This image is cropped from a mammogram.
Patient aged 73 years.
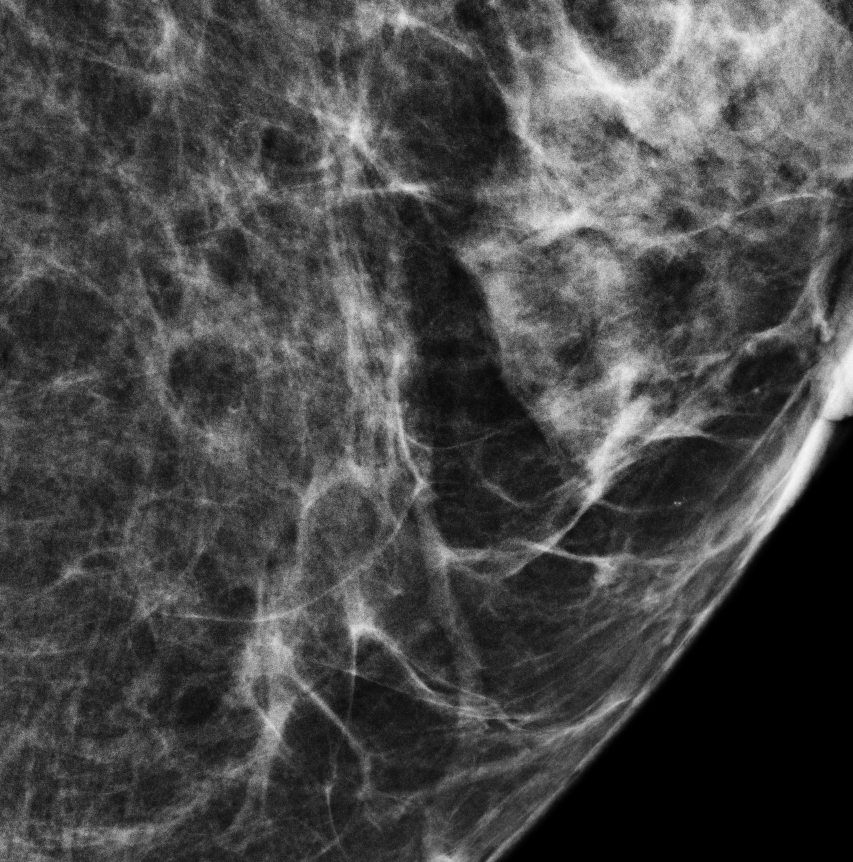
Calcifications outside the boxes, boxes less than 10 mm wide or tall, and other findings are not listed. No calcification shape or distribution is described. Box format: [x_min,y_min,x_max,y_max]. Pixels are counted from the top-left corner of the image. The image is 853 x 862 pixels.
Marked: calcifications, at [169,50,316,224].